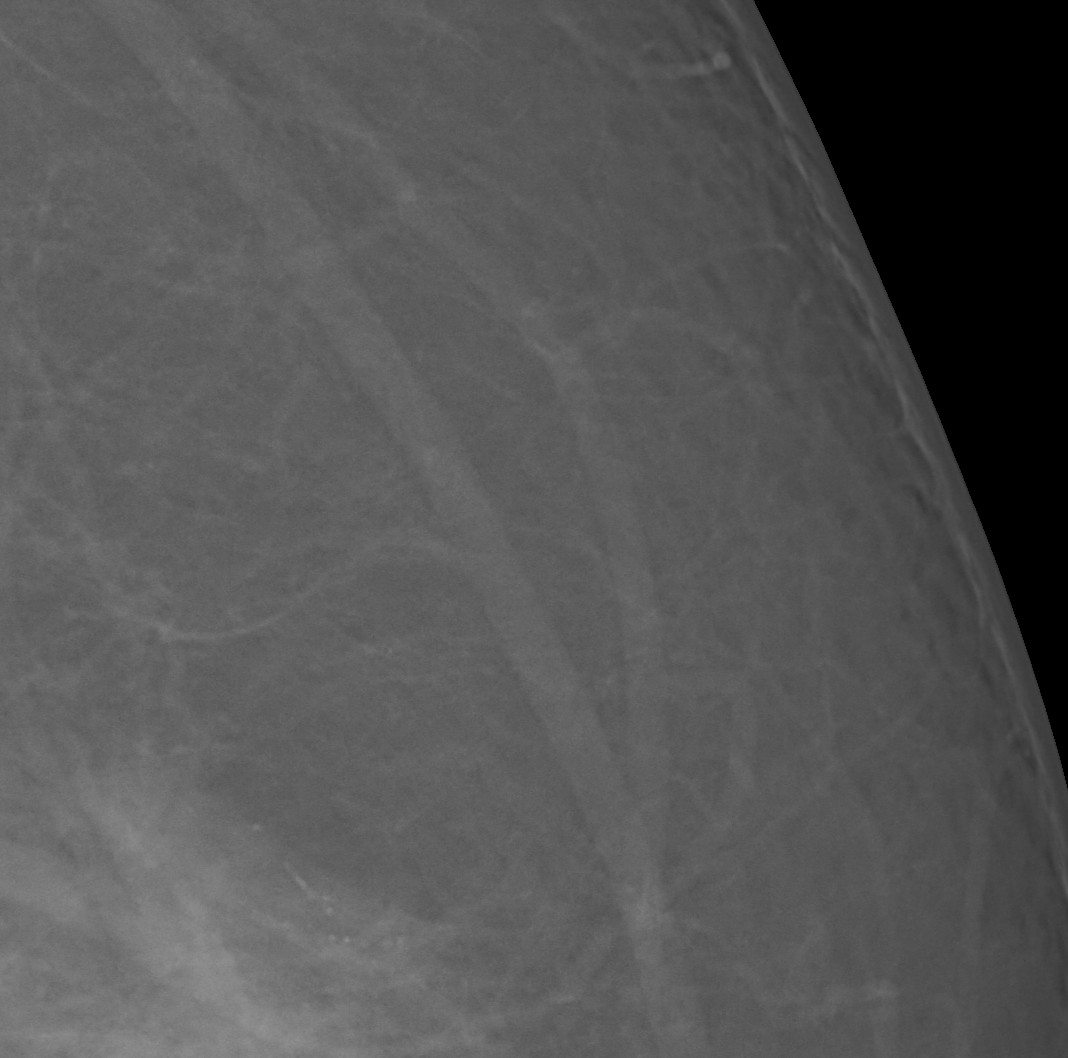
Close-up crop from a mammogram.
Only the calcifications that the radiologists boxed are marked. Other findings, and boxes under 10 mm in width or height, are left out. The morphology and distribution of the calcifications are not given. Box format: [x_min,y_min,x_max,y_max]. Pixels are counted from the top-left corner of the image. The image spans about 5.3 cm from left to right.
{"finding": "microcalcifications", "boxes": [[189,797,417,997]], "box_sizes": ["11 x 10 mm"]}